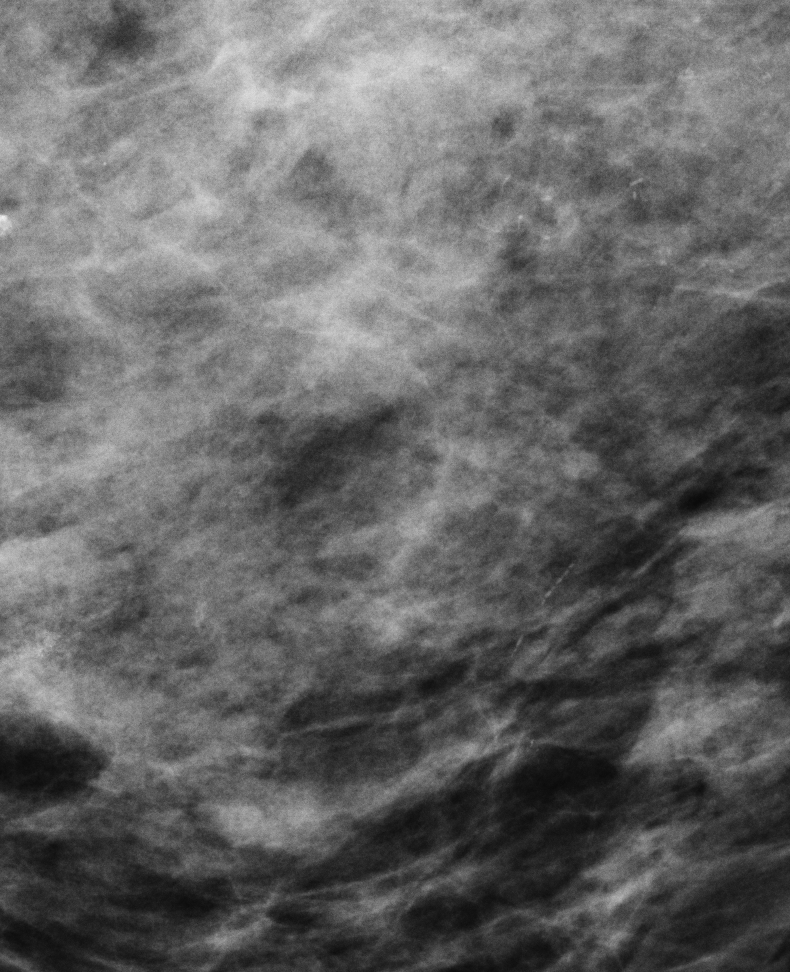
Cropped detail of a digital mammogram.
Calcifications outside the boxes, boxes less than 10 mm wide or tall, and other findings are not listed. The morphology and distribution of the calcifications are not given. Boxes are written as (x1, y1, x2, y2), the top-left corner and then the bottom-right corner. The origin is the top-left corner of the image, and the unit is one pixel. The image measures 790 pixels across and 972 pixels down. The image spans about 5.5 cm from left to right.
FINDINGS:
In the image, one box marks calcifications, at (471, 127, 673, 279).
The box measures about 14 x 11 mm (width x height).